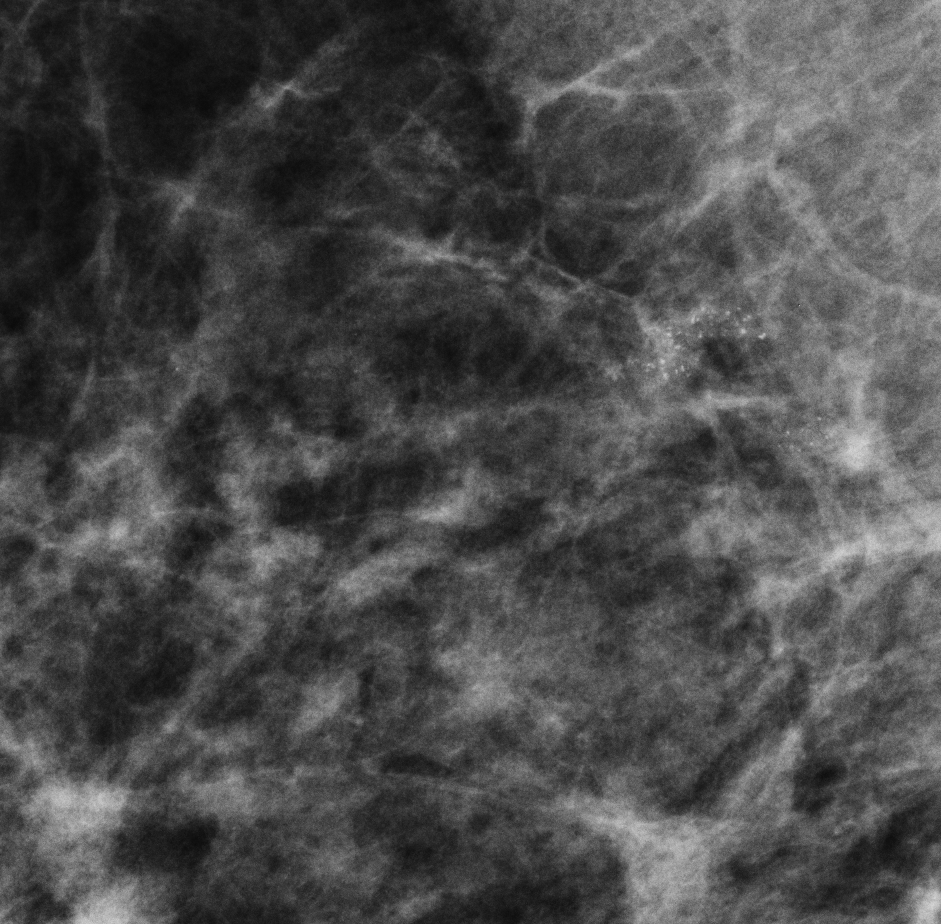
This image is cropped from a mammogram.
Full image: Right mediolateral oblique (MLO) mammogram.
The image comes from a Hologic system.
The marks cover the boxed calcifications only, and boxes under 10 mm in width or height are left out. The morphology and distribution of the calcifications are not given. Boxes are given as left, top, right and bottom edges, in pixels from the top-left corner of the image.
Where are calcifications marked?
The radiologists marked microcalcifications: {"left": 581, "top": 258, "right": 909, "bottom": 483}.